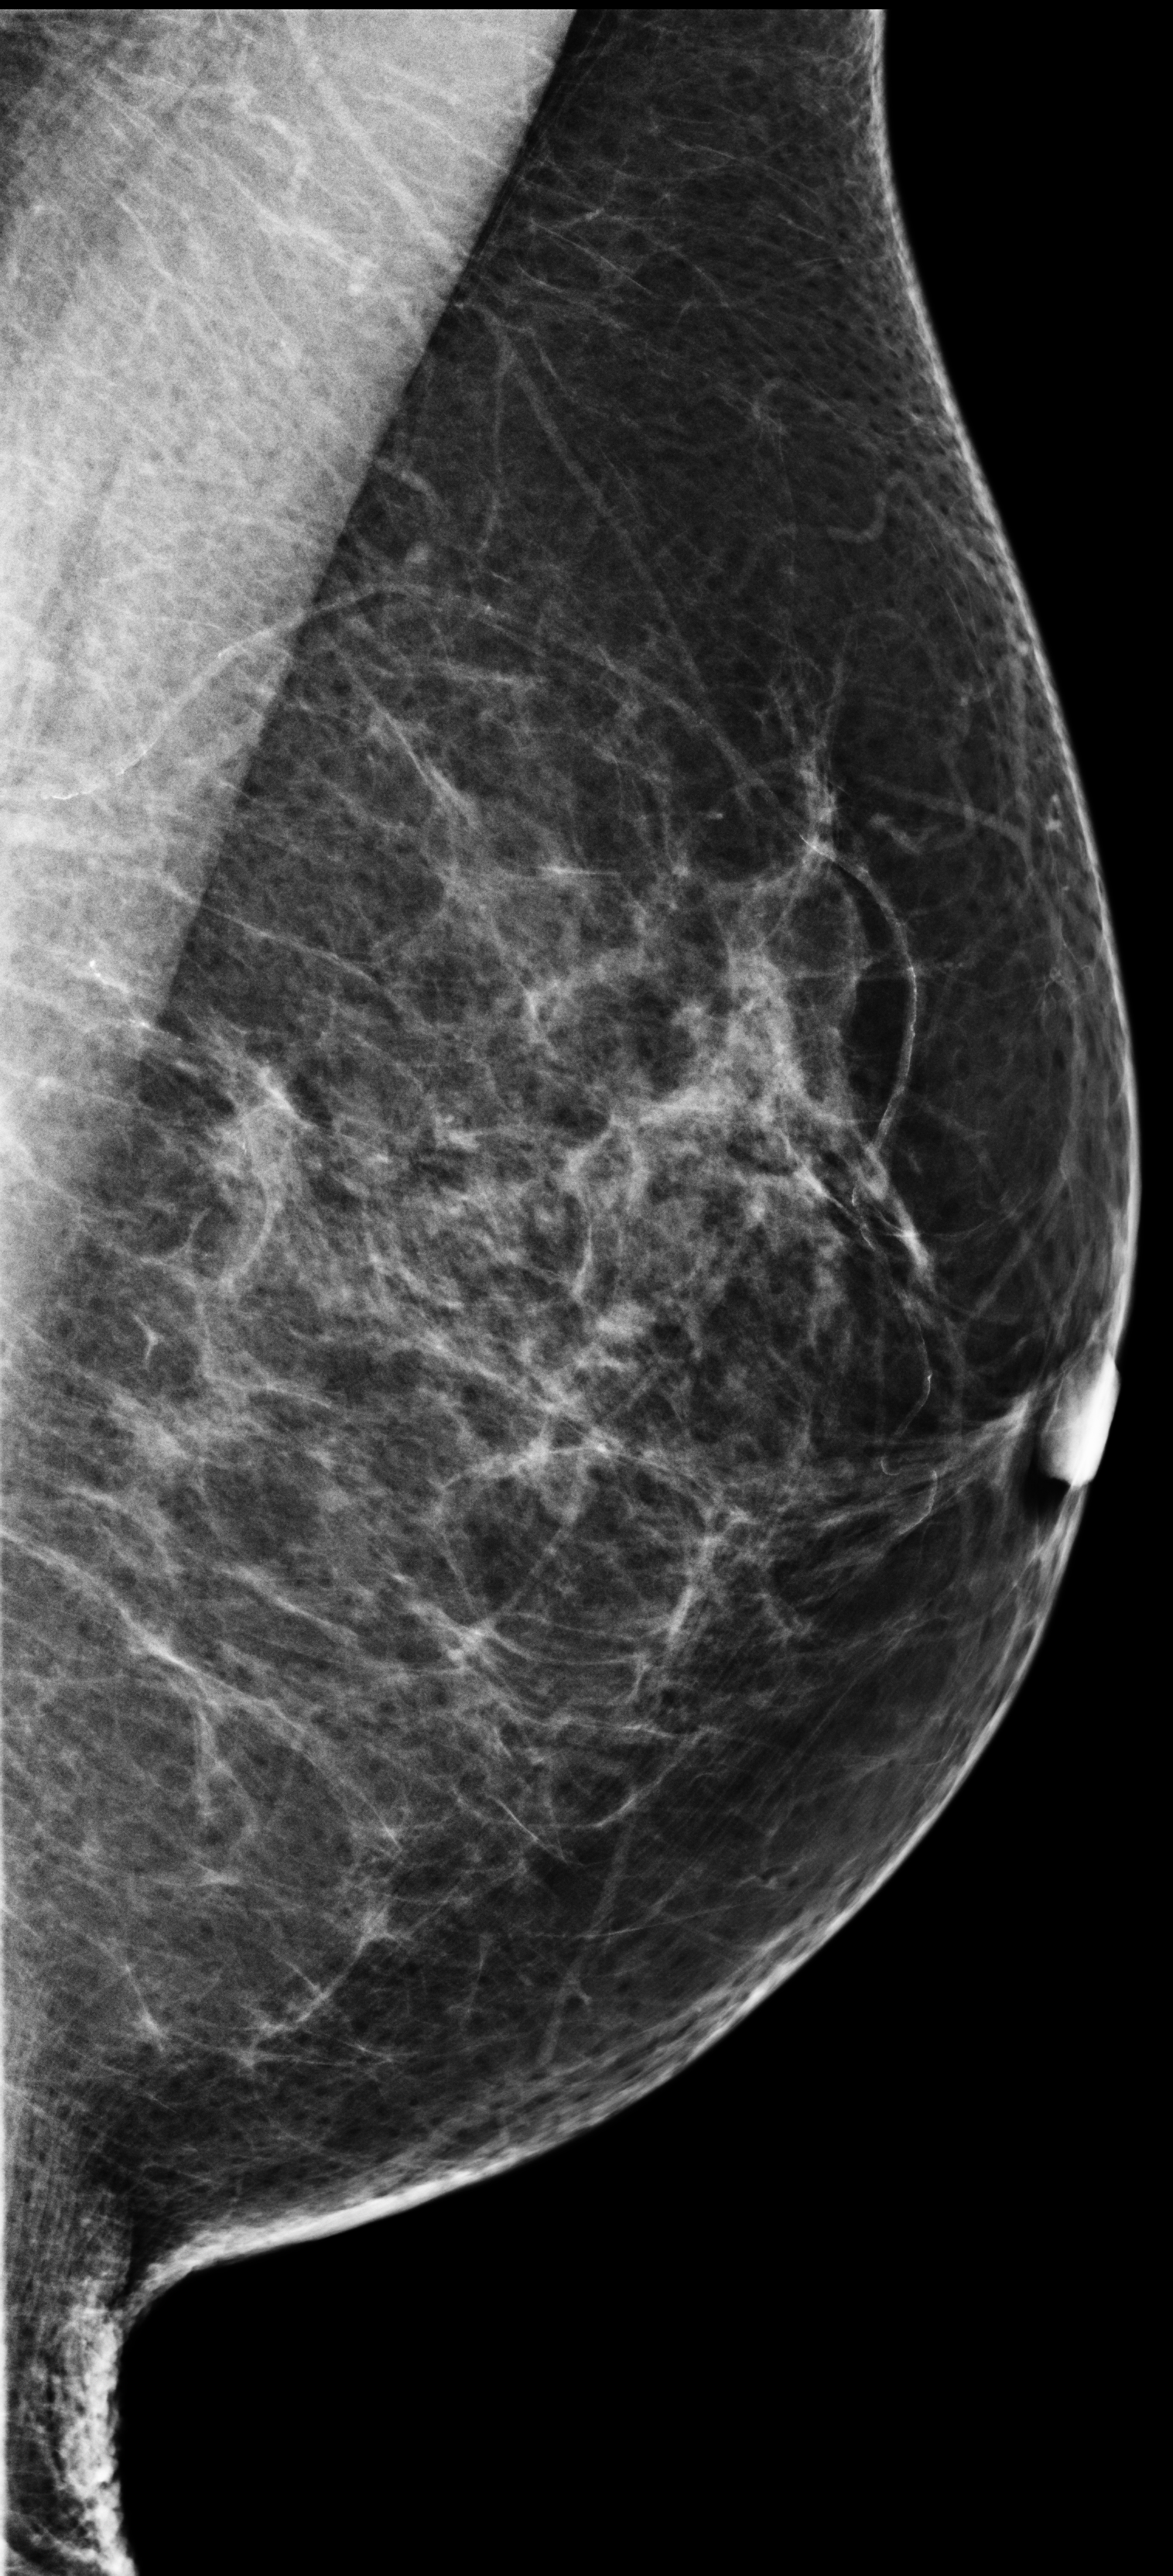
Mammogram of the left breast, mediolateral oblique view.
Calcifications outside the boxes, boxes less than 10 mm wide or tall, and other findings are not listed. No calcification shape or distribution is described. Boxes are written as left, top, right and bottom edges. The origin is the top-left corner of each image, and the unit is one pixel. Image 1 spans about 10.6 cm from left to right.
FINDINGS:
Microcalcifications are marked in image 1 (one box): (left=71, top=954, right=241, bottom=1076).
The box measures about 15 x 11 mm (width x height).
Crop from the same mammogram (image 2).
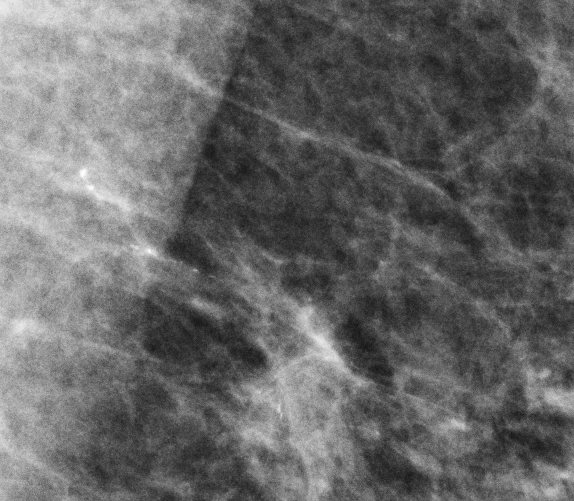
Within this crop (image 2) the box around the marked calcifications lies at (left=56, top=160, right=276, bottom=318).